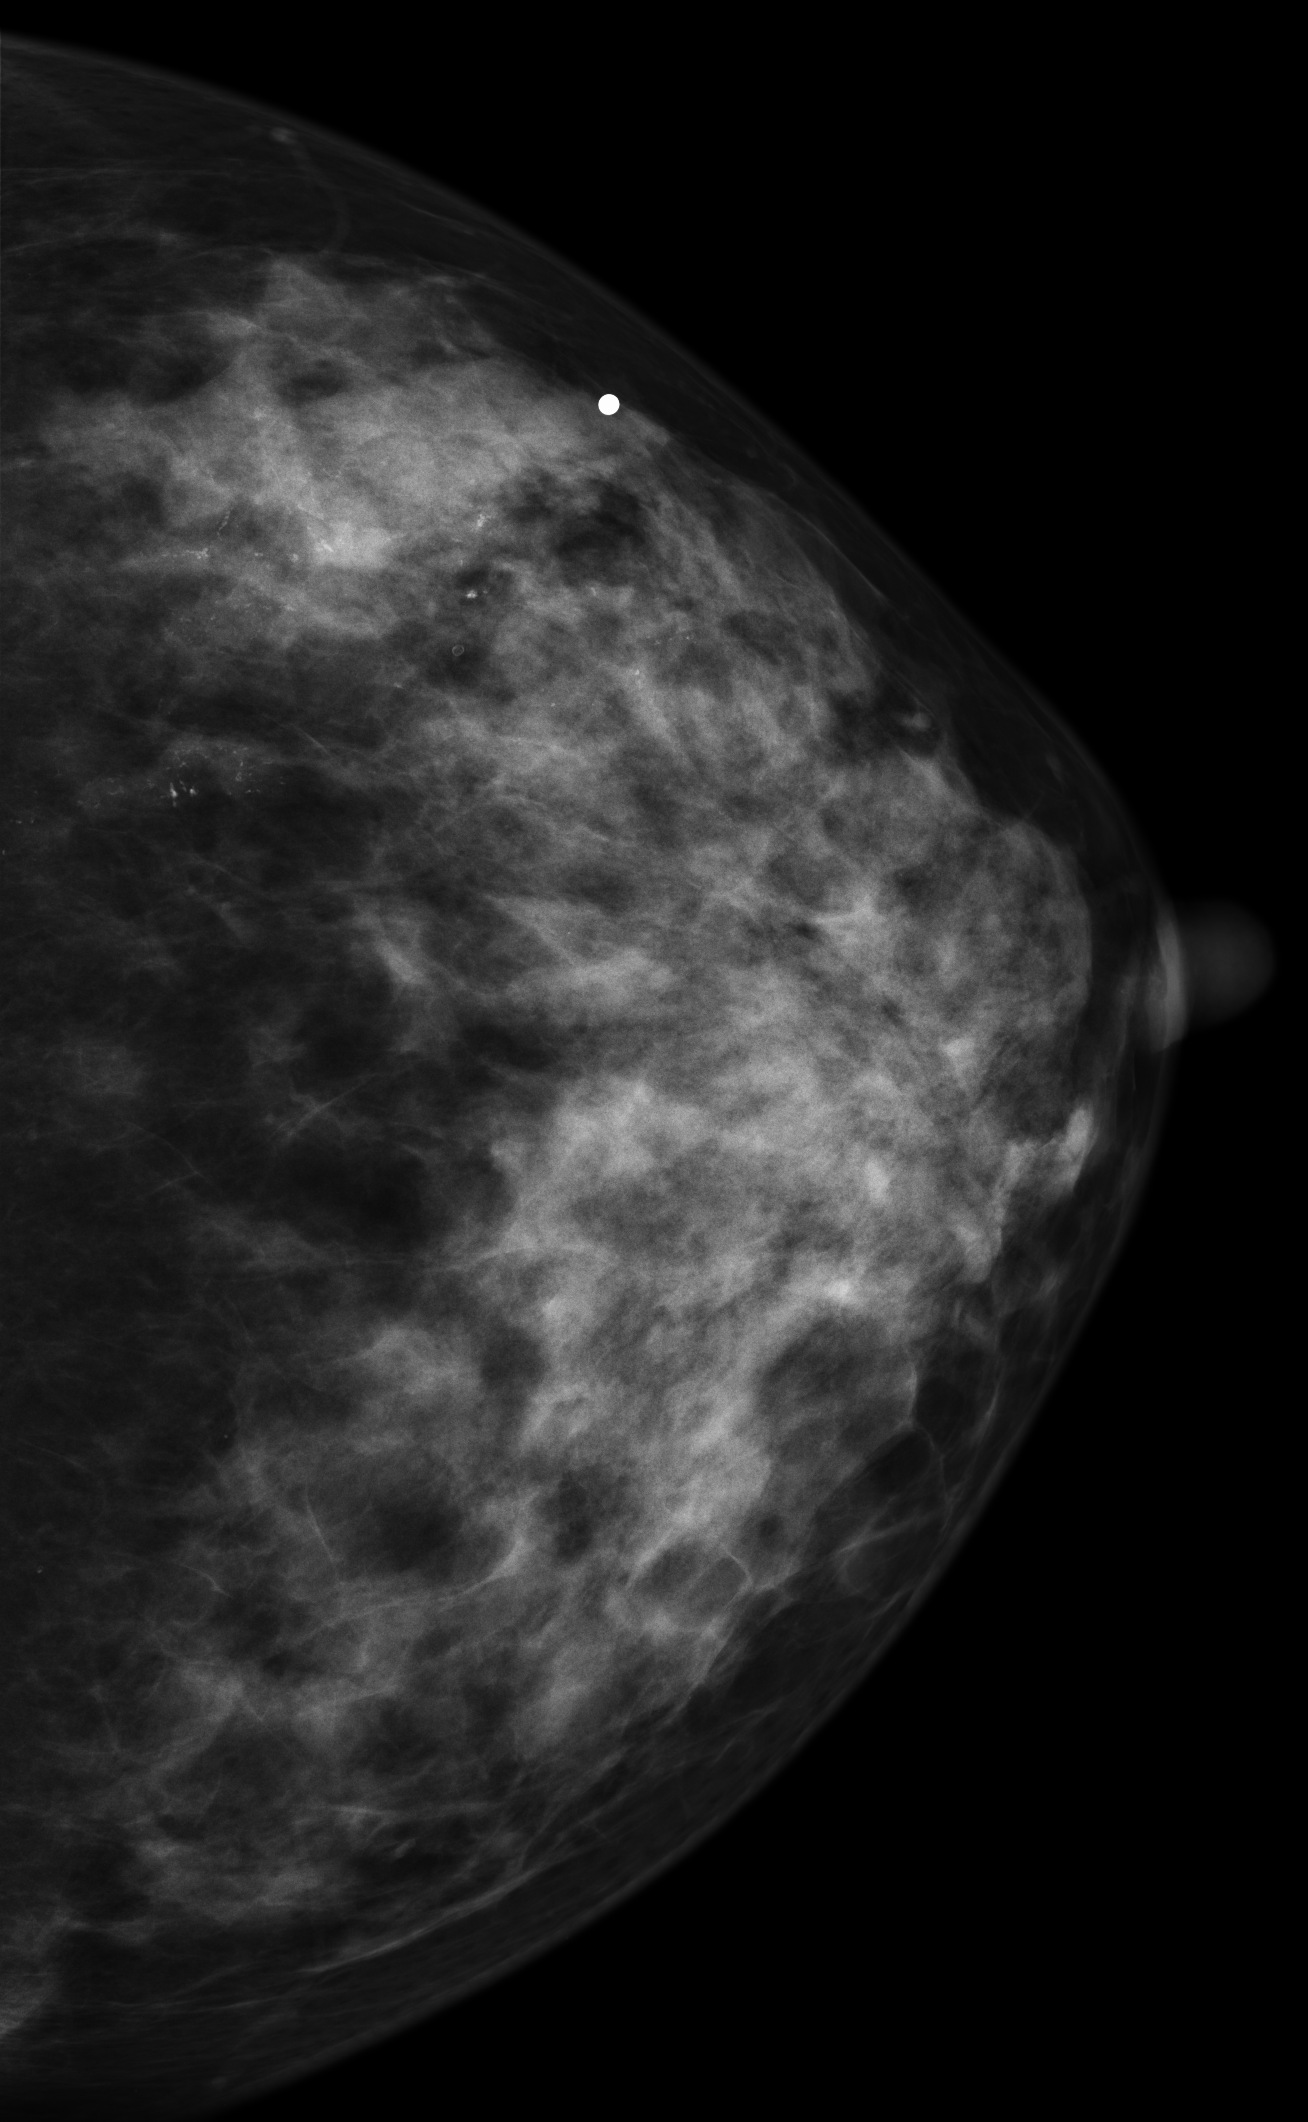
Mammogram of the left breast, craniocaudal (CC) view.
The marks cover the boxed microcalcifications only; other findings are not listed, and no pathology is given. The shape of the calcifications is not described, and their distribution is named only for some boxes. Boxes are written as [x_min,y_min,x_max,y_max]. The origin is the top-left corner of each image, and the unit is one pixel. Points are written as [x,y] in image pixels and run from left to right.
In image 1, one box marks microcalcifications, at [1,470,703,829].
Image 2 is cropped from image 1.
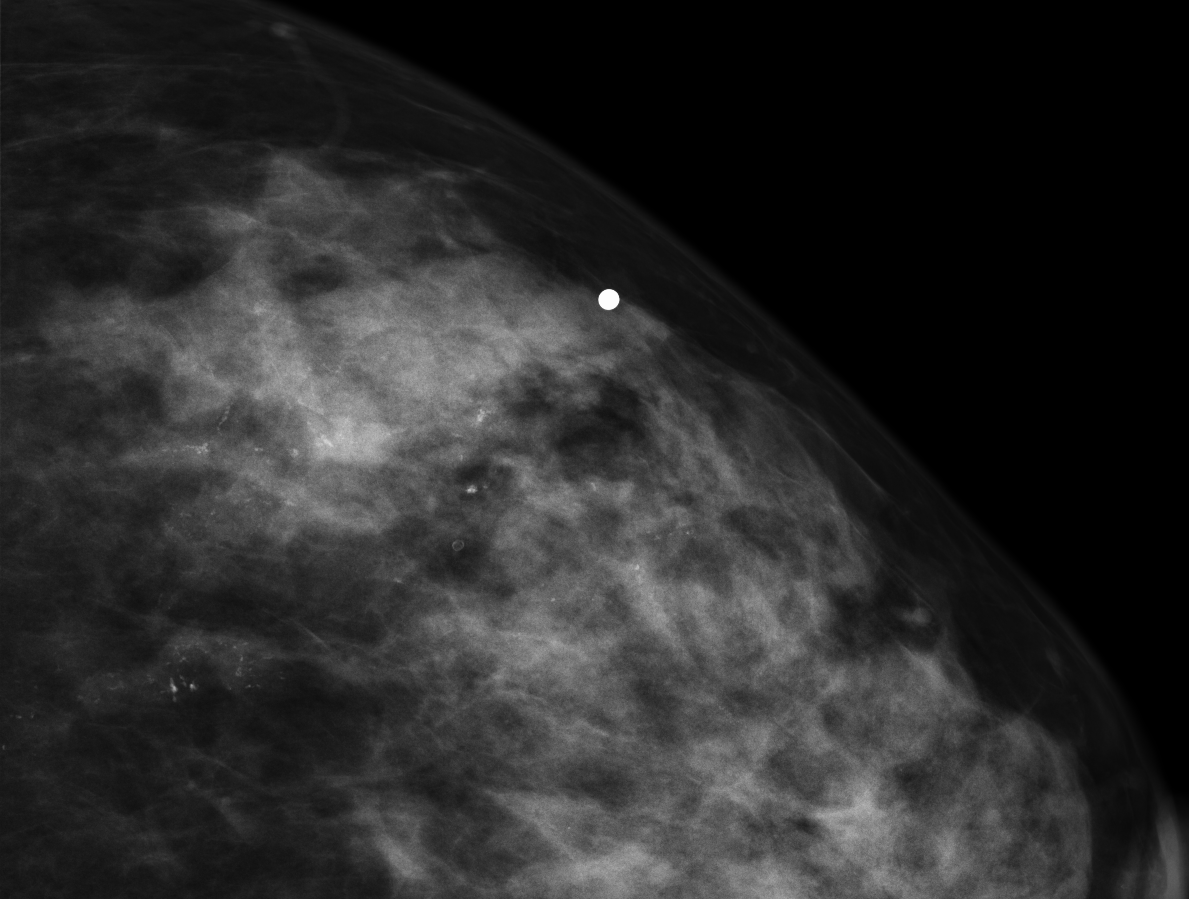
Microcalcifications are marked in image 2 (one box): [1,365,703,724].
The radiologists marked 51 calcifications individually in image 2, at [10,715], [19,717], [32,716], [35,687], [80,697], [96,701], [111,675], [122,686], [150,679], [161,595], [161,692], [167,663], [169,607], [174,688], [174,699], [175,450], [181,514], [183,658], [184,683], [191,685], [199,452], [203,447], [206,651], [212,513], [225,418], [228,407], [229,688], [234,647], [237,673], [241,659], [245,643], [247,500], [249,686], [250,669], [256,449], [258,685], [268,657], [281,677], [295,451], [309,423], [329,443], [398,580], [479,419], [485,486], [542,584], [553,599], [594,487], [637,567], [657,537], [670,534], [687,533].